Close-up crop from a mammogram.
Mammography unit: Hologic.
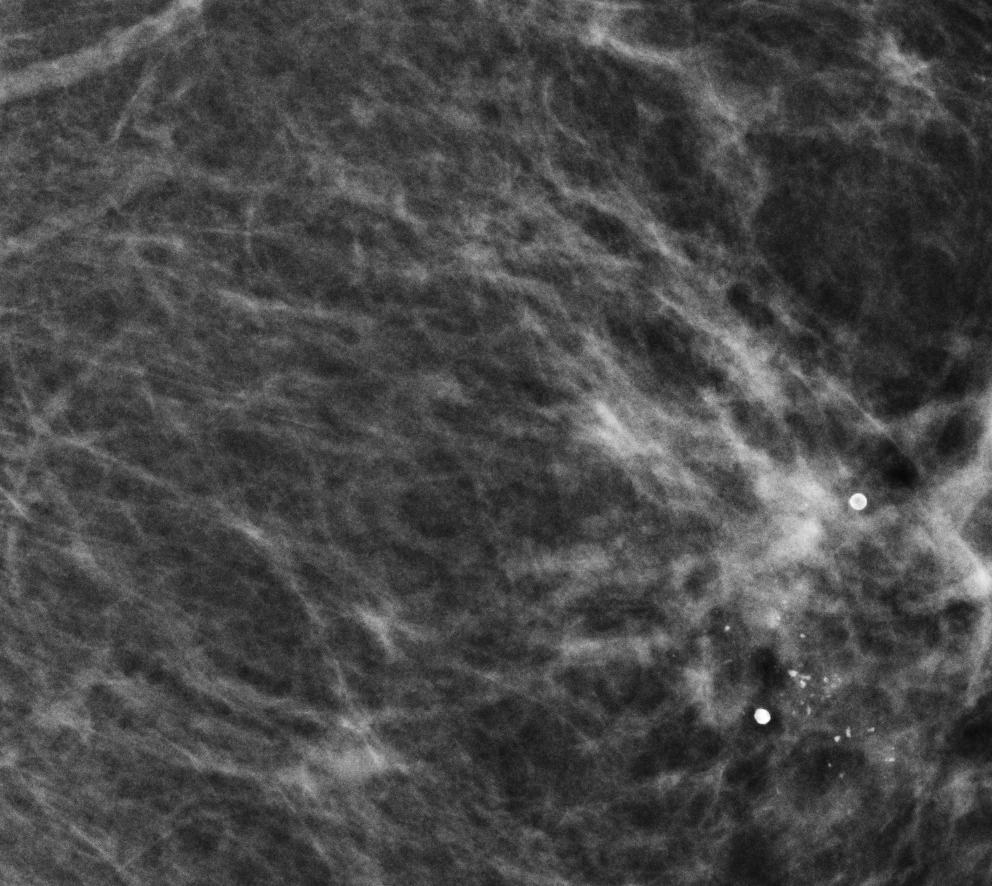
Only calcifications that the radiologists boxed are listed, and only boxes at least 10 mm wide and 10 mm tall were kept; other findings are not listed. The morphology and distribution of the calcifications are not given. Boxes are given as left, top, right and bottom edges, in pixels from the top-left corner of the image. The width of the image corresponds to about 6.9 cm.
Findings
The radiologists marked microcalcifications: {"left": 740, "top": 538, "right": 950, "bottom": 812}.
The box measures about 15 x 19 mm (width x height).